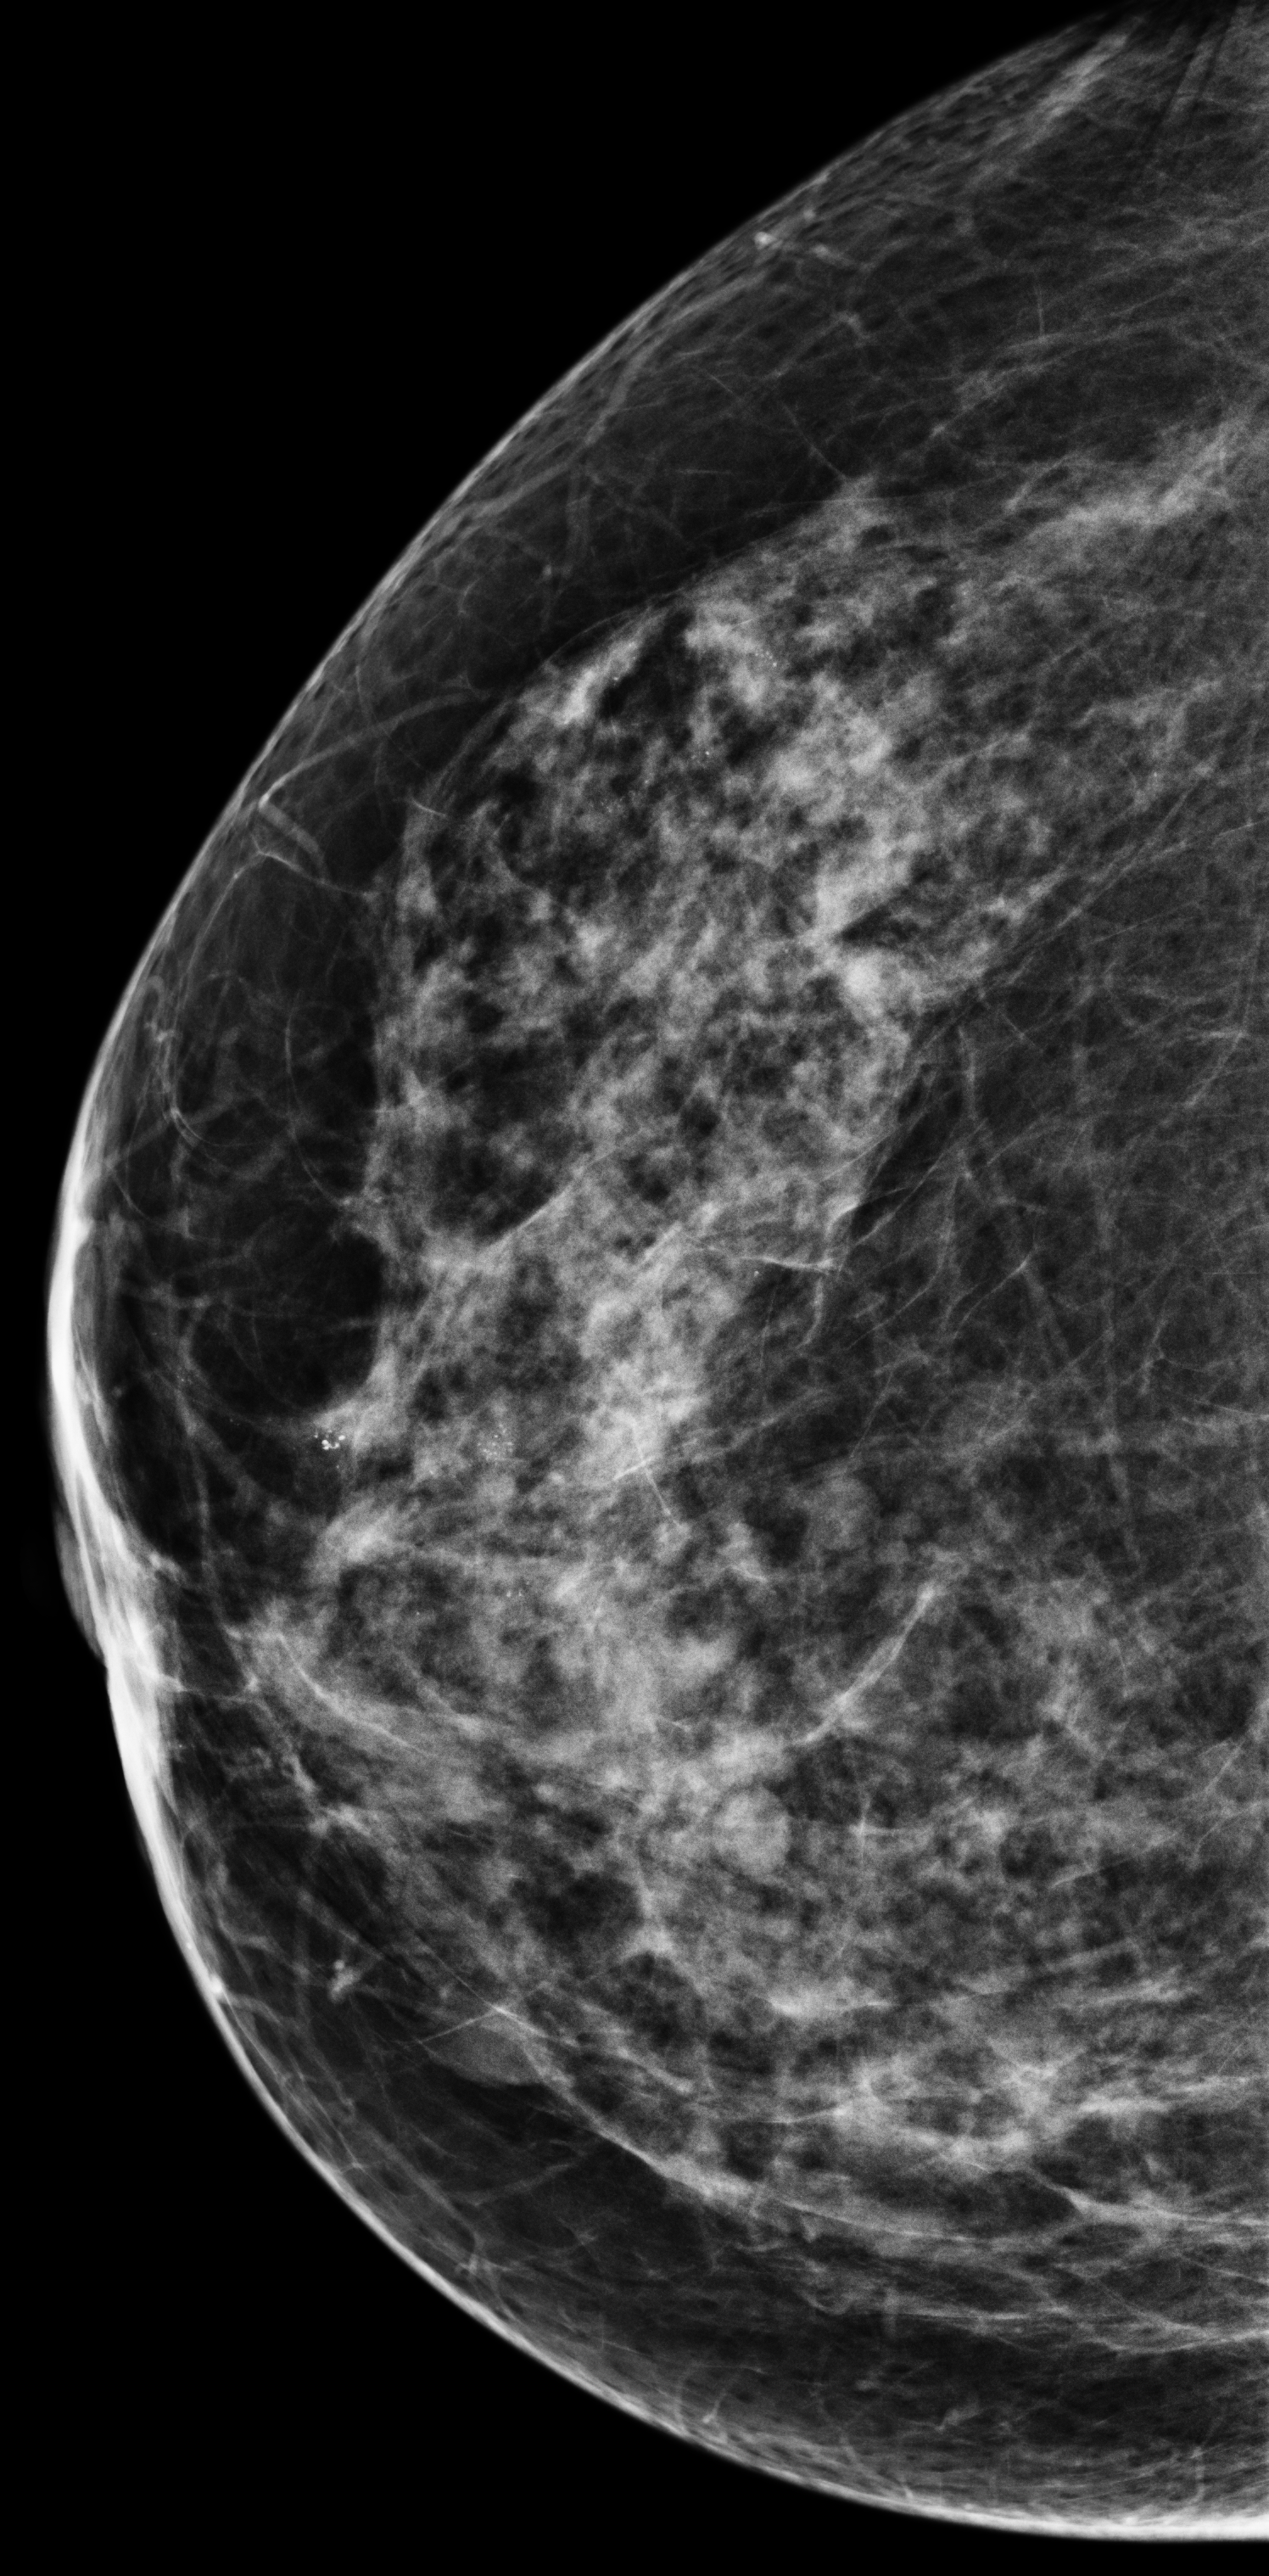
This is the craniocaudal (CC) view of the right breast.
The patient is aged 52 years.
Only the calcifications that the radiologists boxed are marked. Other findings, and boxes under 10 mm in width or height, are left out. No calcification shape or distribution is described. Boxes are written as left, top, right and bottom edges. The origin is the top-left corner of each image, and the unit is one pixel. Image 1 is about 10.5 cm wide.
Marked microcalcifications in image 1: (left=417, top=1392, right=554, bottom=1626); (left=677, top=578, right=827, bottom=723)
Box sizes (width x height): about 11 x 19 mm; 12 x 12 mm
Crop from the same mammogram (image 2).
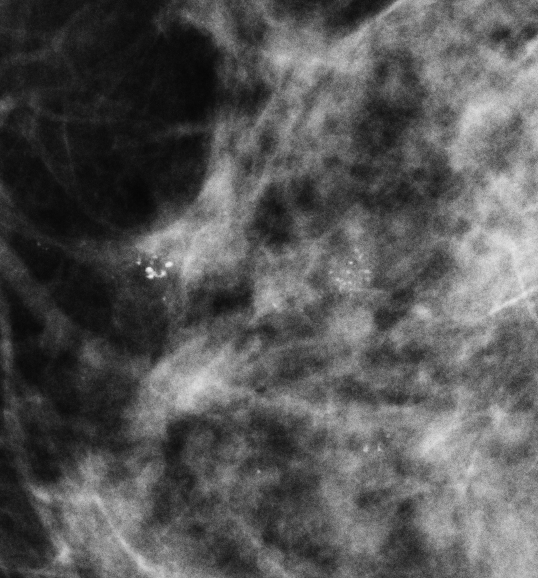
Marked microcalcifications in image 2: (left=258, top=211, right=419, bottom=486)
Image 2 contains the first of the boxes listed for image 1.
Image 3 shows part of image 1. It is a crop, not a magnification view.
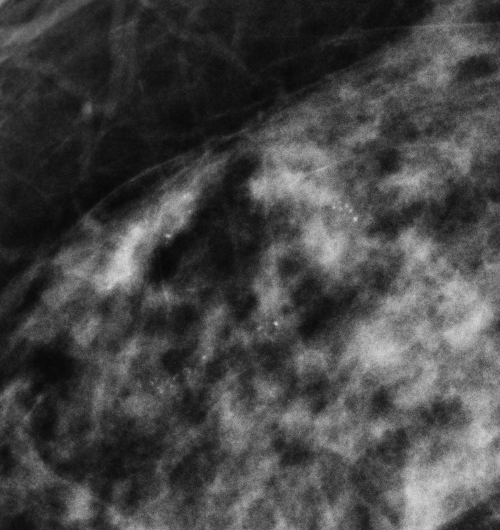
Marked microcalcifications in image 3: (left=240, top=117, right=417, bottom=288)
Image 3 contains the second of the boxes listed for image 1.